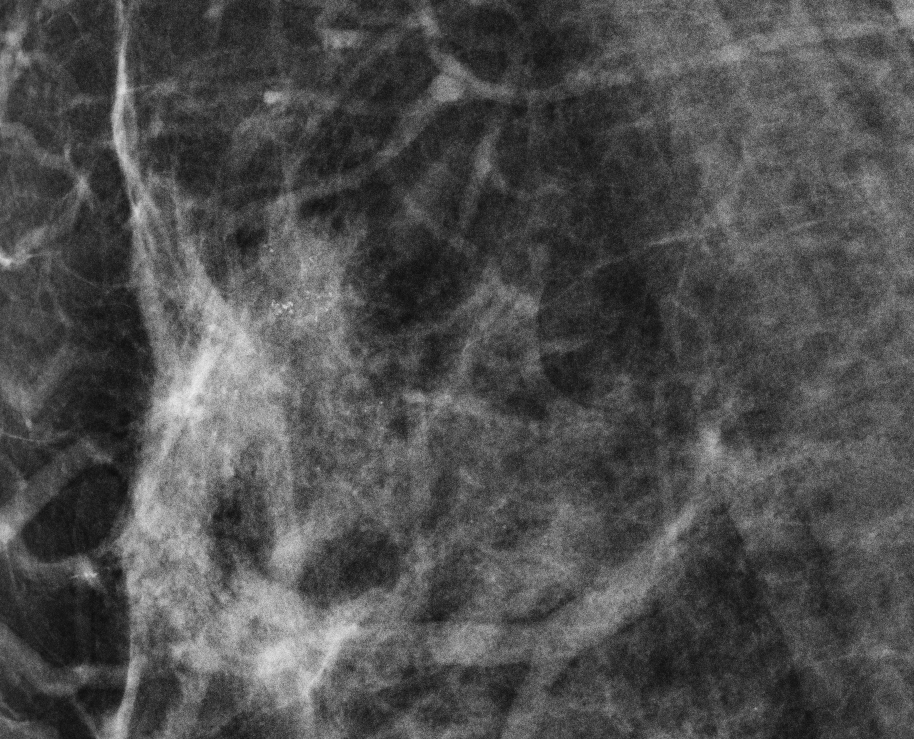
Part of a mammogram, cropped from the full view.
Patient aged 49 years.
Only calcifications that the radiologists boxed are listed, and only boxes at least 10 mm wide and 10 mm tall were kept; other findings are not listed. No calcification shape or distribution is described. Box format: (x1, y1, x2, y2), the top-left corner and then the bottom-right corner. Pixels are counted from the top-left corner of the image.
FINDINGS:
The radiologists marked calcifications: (223, 206, 382, 379).